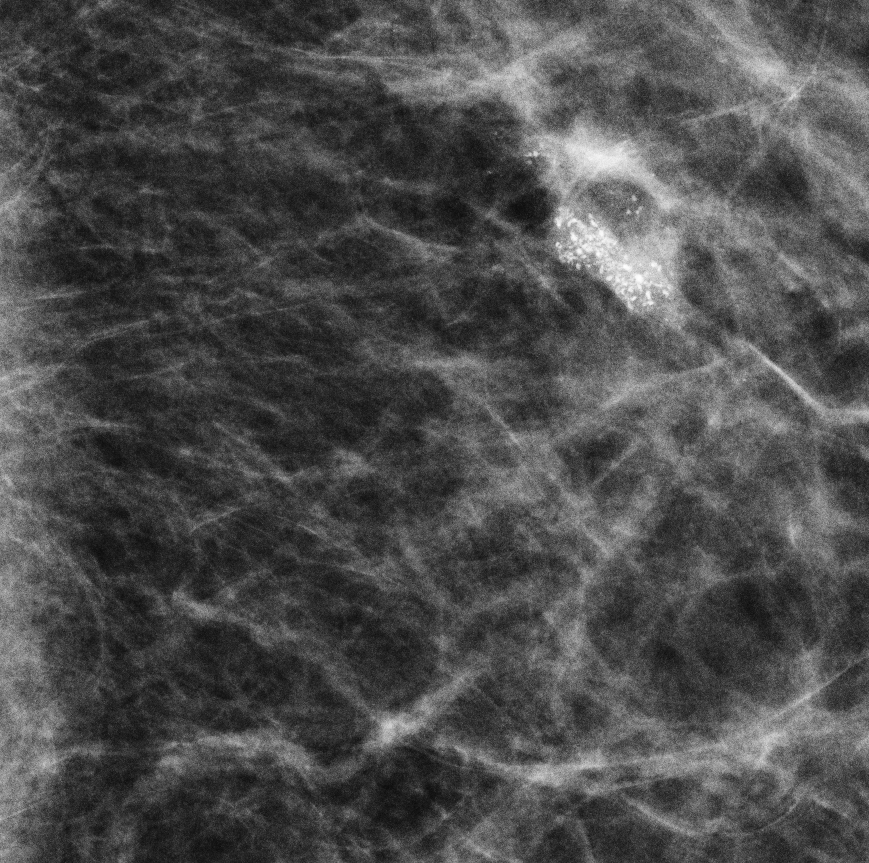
Cropped detail of a digital mammogram.
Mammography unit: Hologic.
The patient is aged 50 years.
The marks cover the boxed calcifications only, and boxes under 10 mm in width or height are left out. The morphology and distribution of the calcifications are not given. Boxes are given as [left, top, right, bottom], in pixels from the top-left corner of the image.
Calcifications are marked (one box): [518, 176, 708, 347].